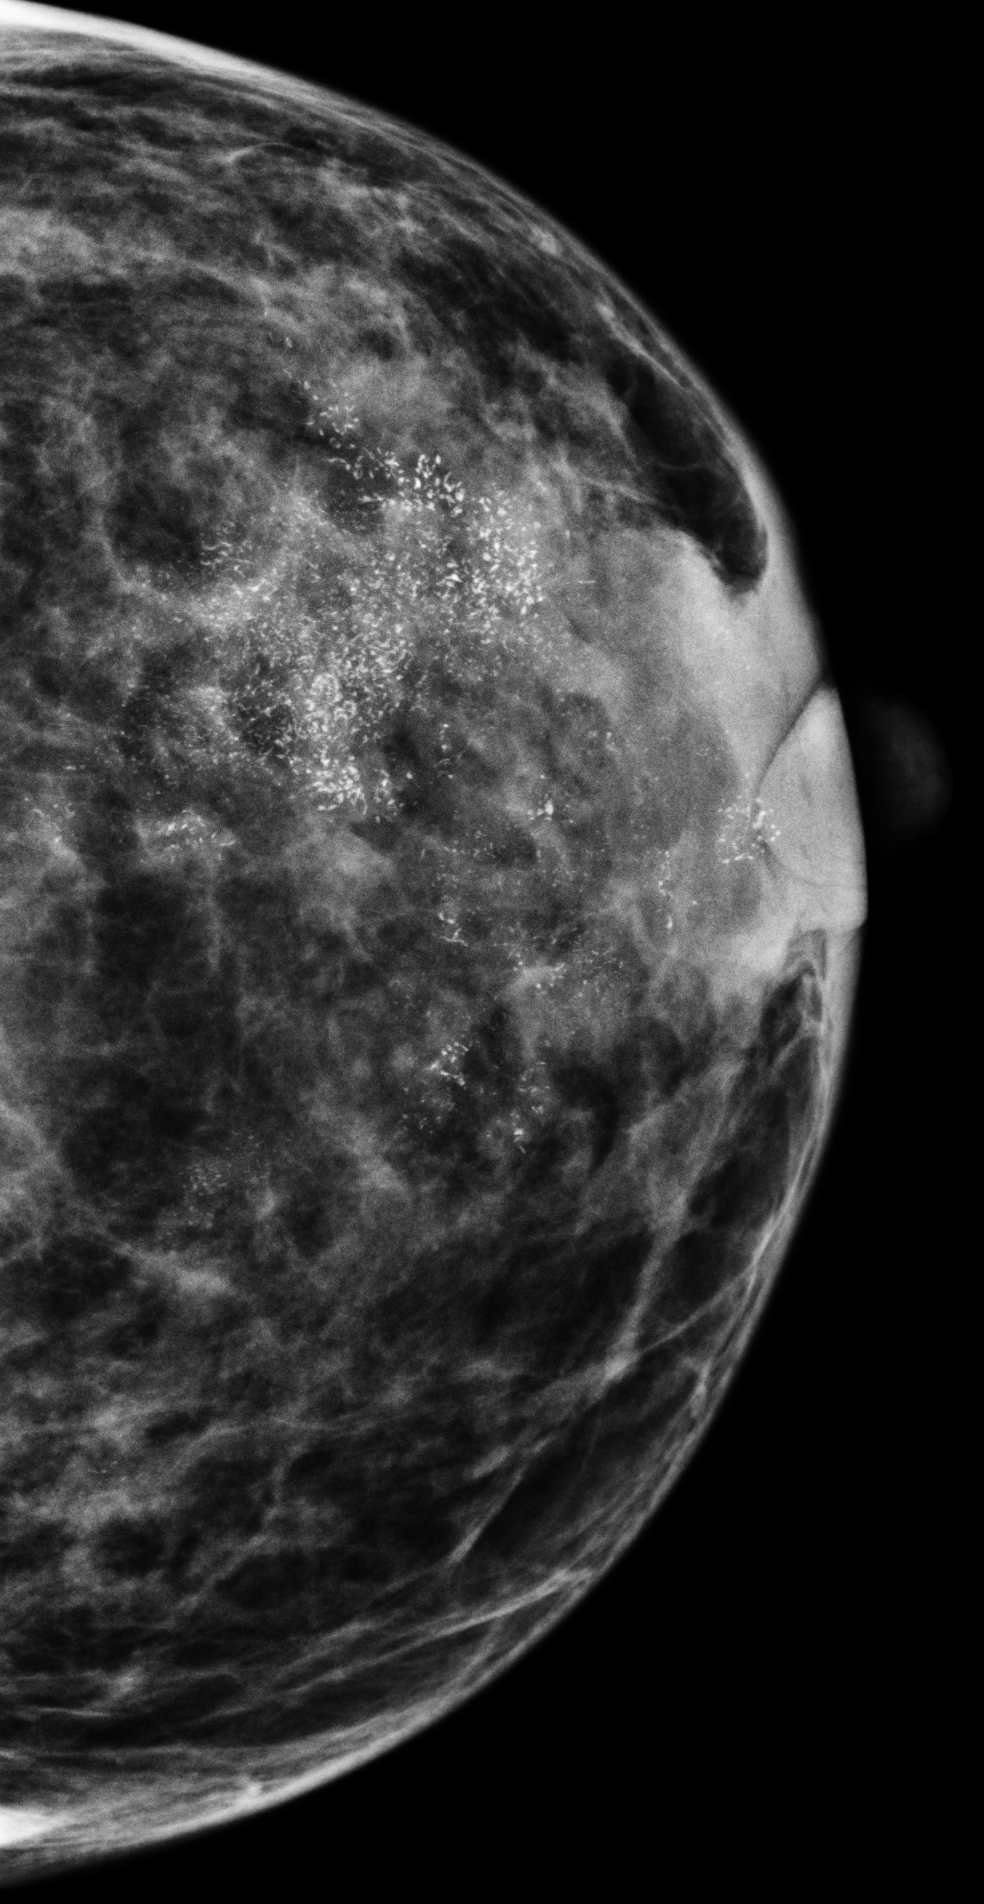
Cropped detail of a digital mammogram.
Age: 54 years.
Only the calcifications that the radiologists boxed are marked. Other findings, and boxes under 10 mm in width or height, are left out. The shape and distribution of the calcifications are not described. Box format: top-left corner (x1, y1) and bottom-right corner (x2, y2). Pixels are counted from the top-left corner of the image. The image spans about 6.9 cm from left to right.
Marked calcifications: {"x1": 9, "y1": 312, "x2": 805, "y2": 1235}
Box size (width x height): about 56 x 65 mm